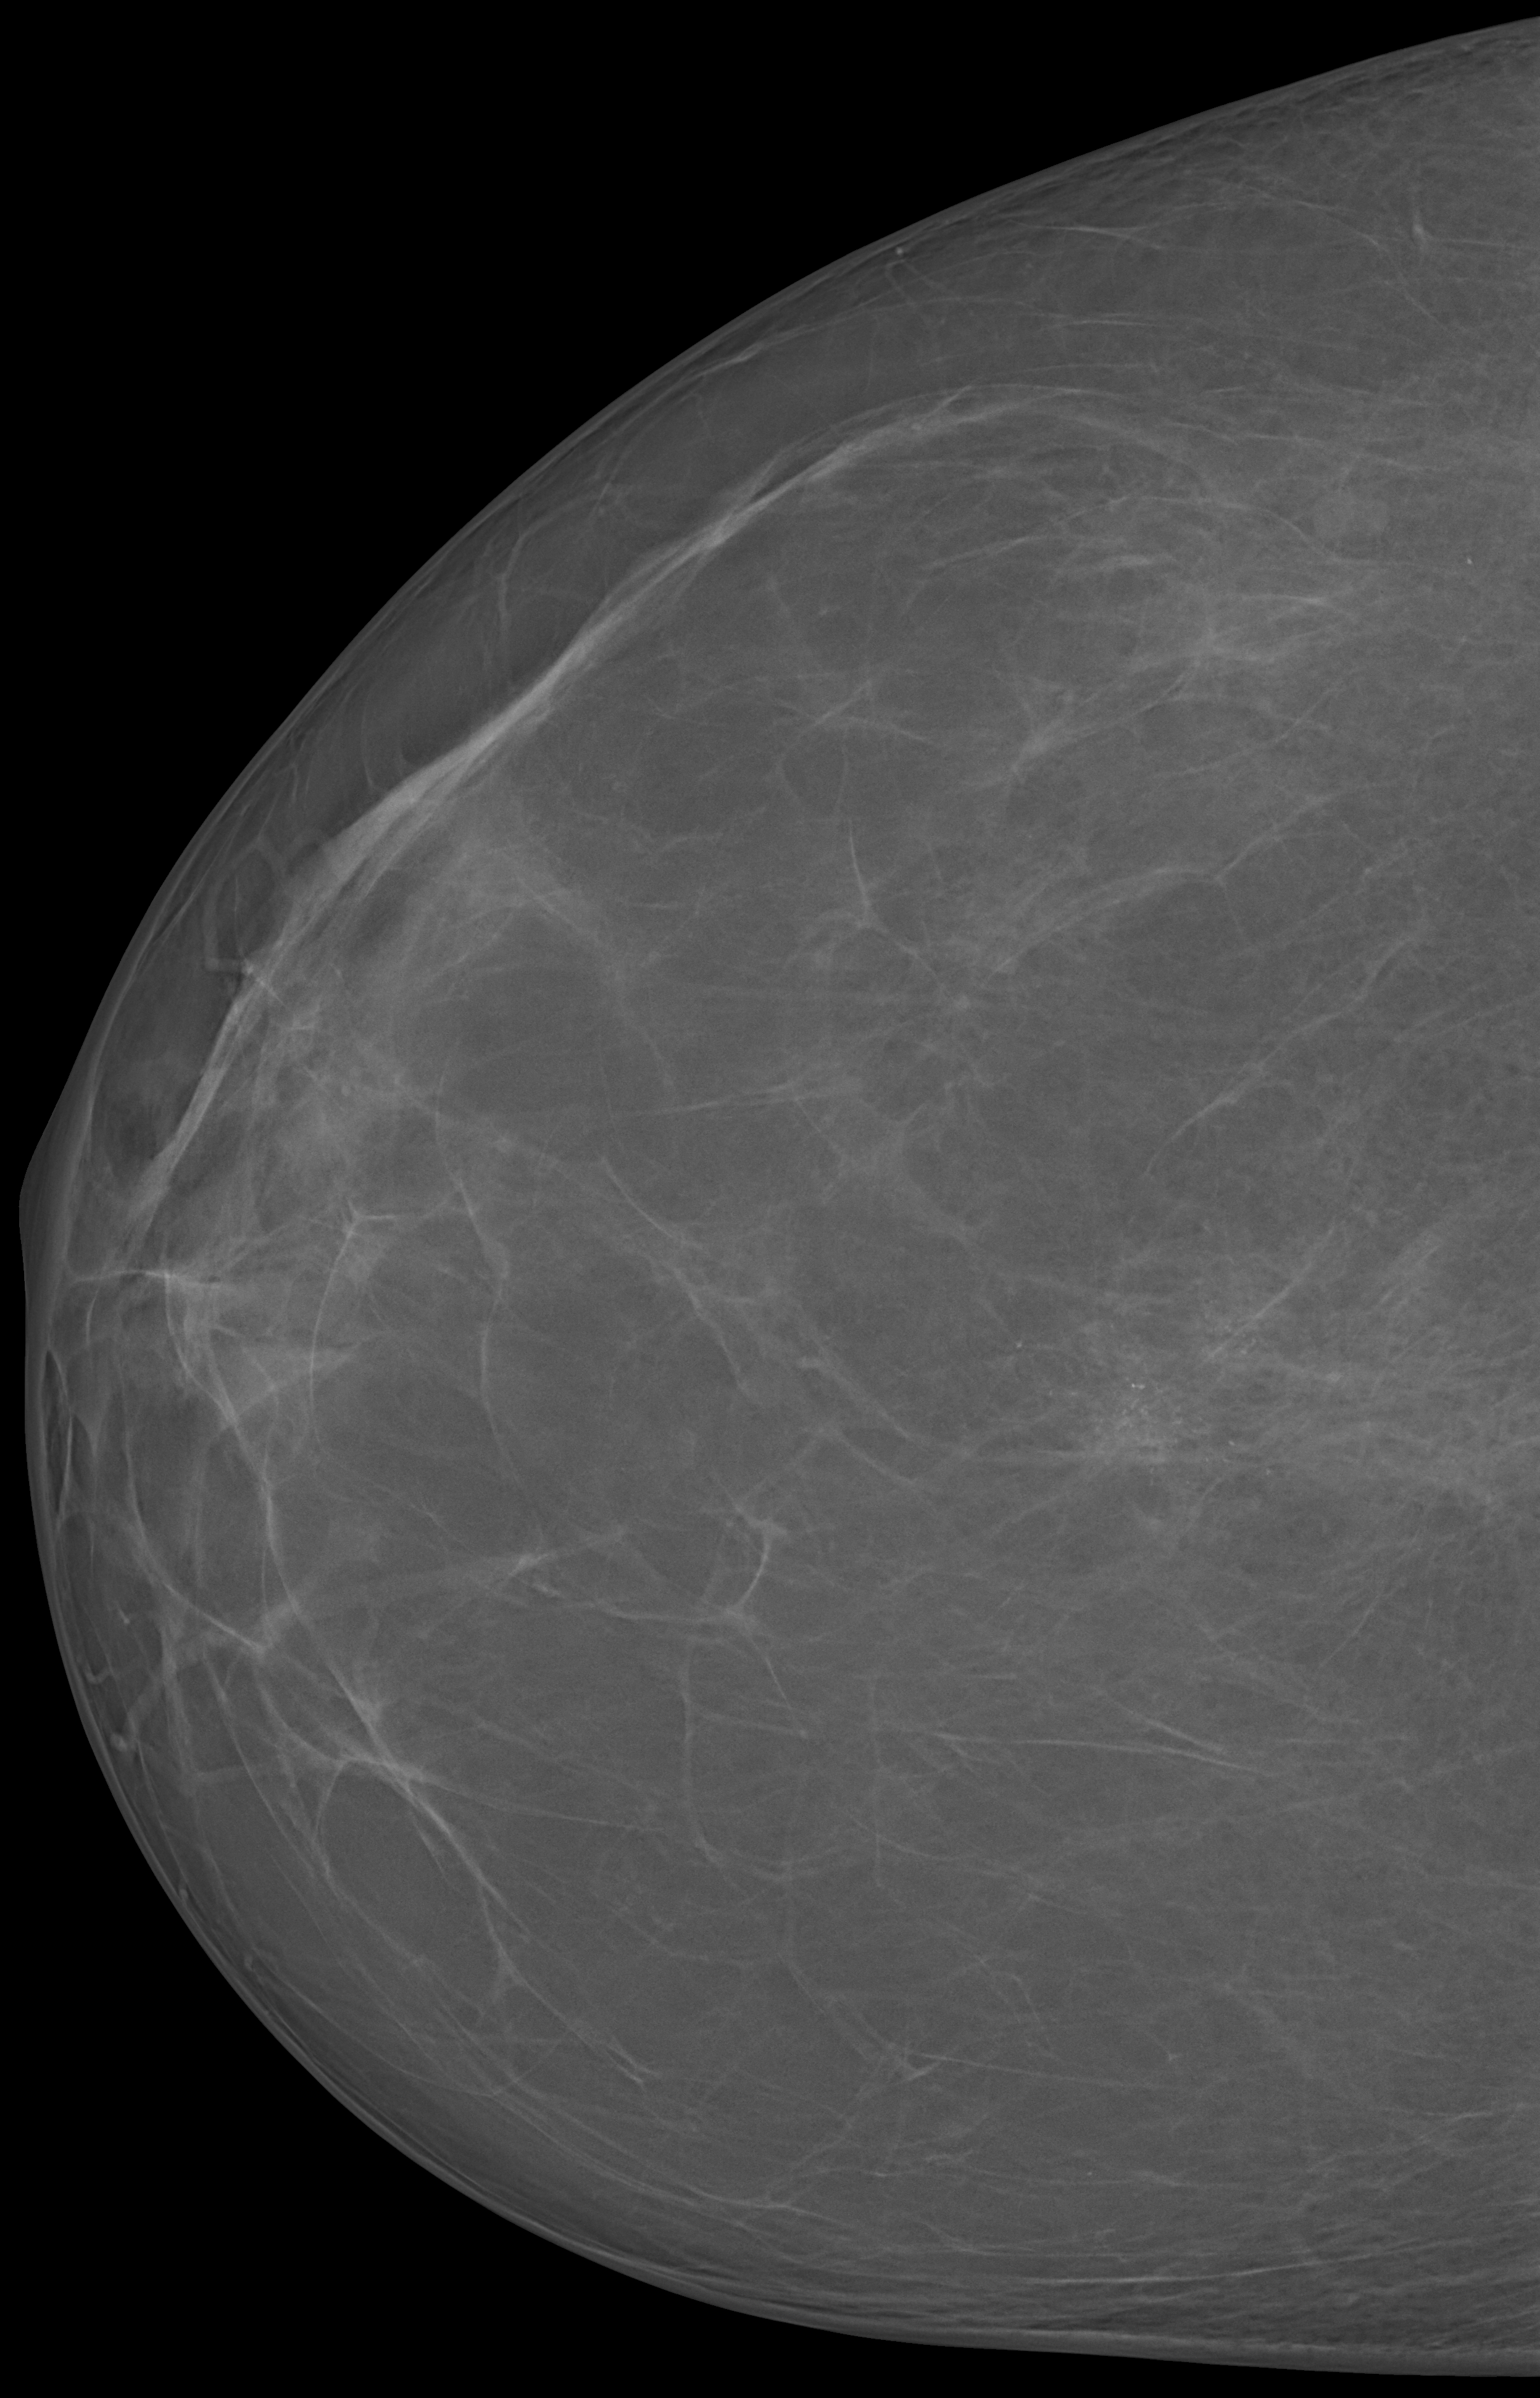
Mammogram of the right breast, craniocaudal (CC) view.
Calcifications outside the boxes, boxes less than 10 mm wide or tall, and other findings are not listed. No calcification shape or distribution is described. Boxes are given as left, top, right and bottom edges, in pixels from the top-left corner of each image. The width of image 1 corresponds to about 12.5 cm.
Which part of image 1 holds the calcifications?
The radiologists marked calcifications in image 1: (left=998, top=1256, right=1312, bottom=1527).
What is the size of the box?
Size of the box: about 25 x 22 mm (width x height).
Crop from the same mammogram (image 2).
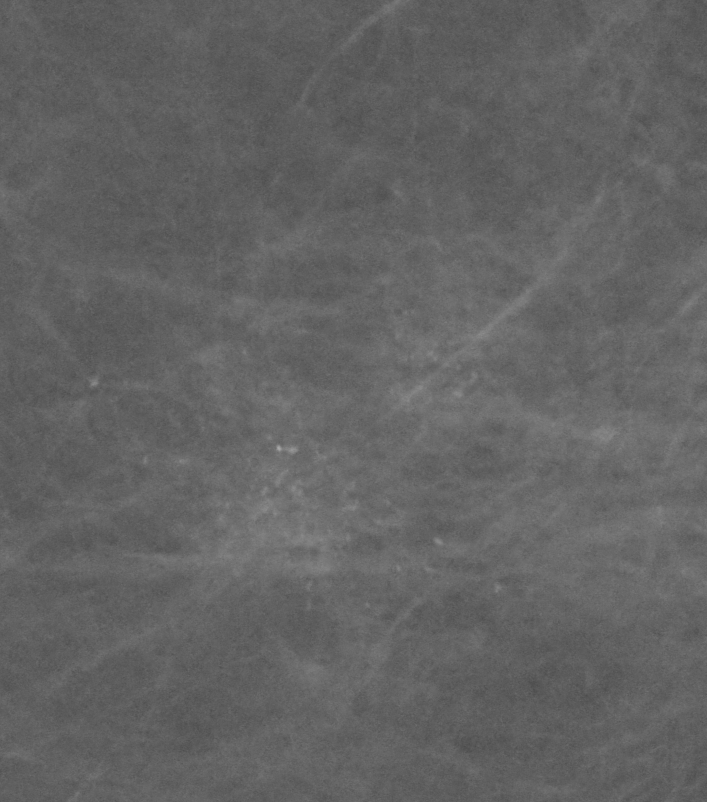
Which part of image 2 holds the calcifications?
Within this crop (image 2) the box around the marked calcifications lies at (left=60, top=238, right=568, bottom=677).